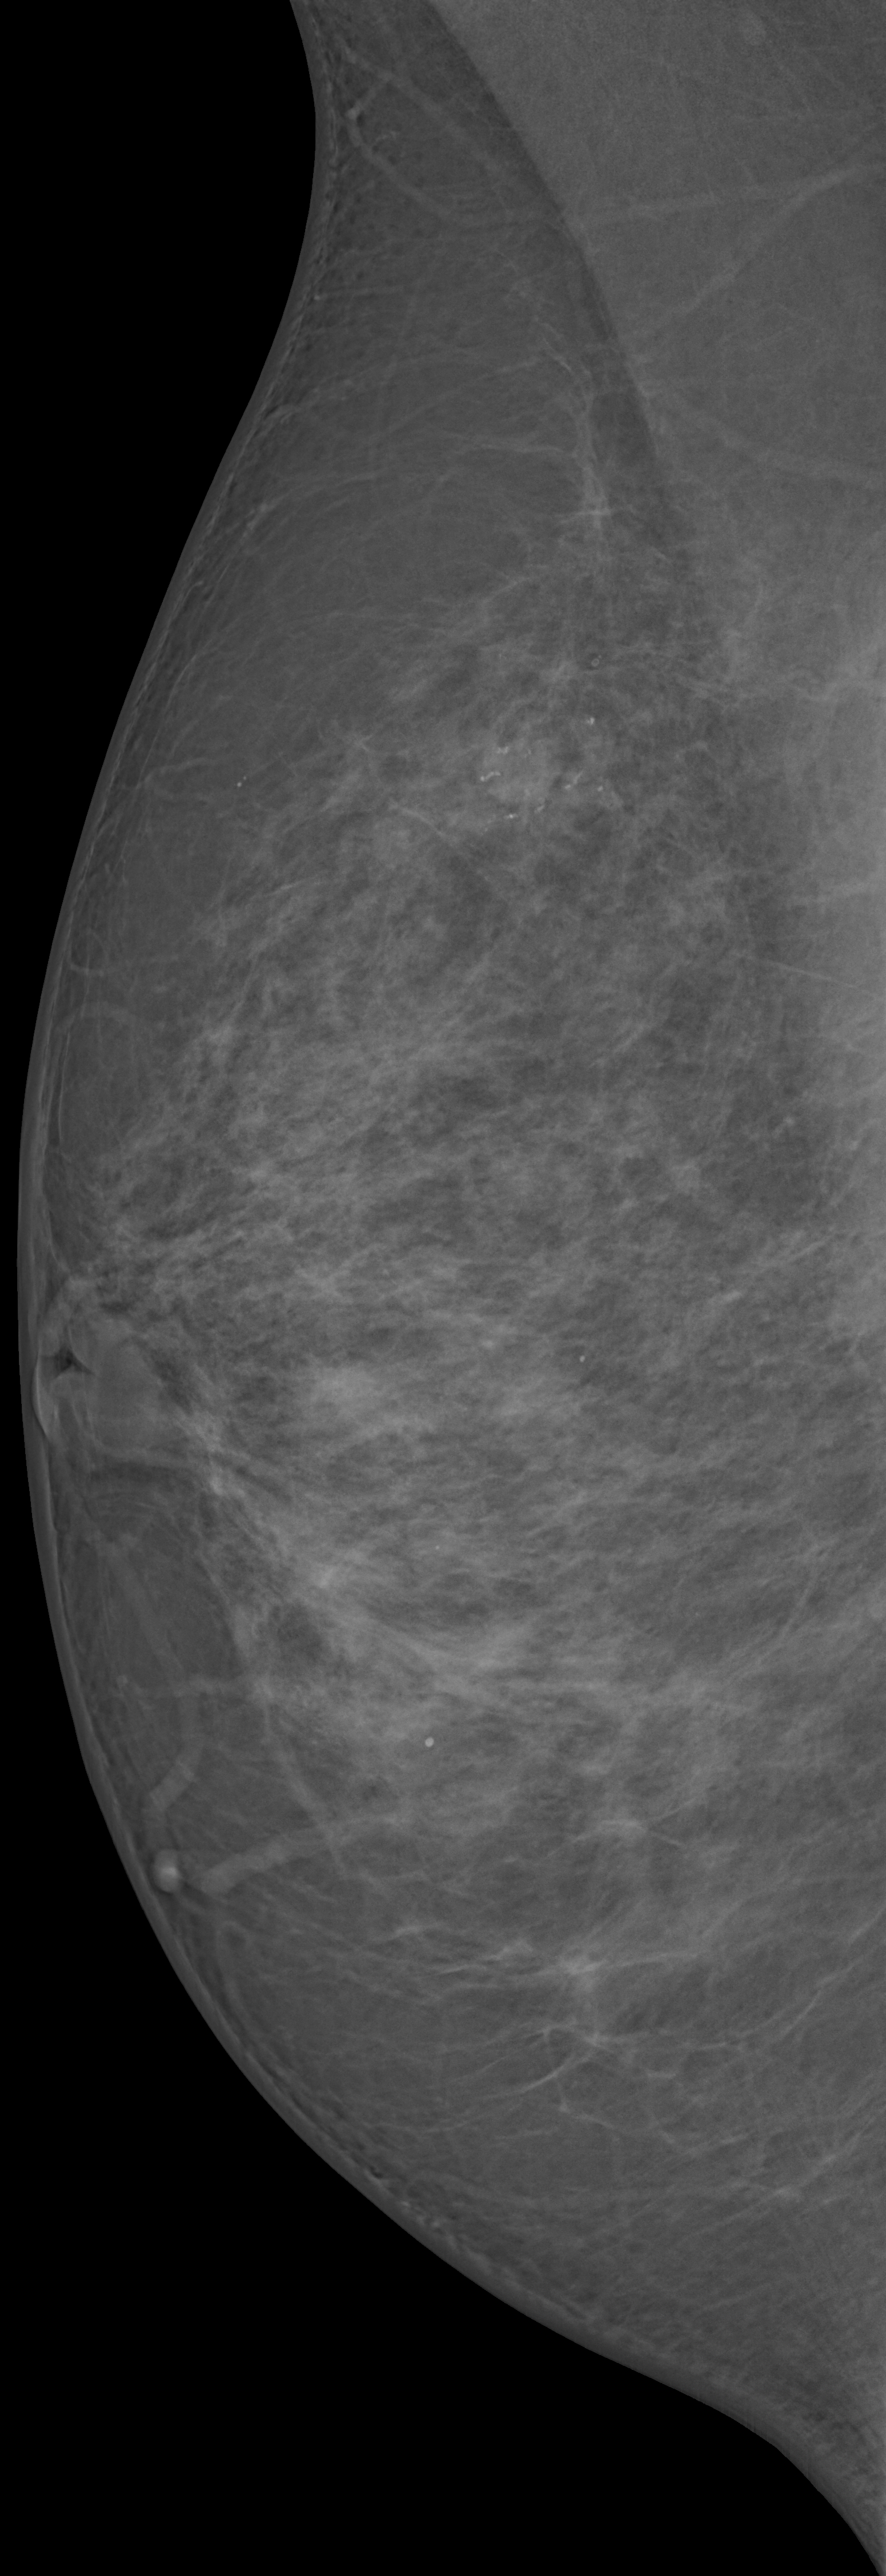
Digital mammography, right breast, MLO projection.
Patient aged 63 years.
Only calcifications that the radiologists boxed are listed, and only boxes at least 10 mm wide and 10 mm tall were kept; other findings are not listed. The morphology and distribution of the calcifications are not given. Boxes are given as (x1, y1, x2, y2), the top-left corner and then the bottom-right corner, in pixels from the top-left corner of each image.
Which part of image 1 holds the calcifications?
The radiologists marked microcalcifications in image 1: (469, 713, 619, 833).
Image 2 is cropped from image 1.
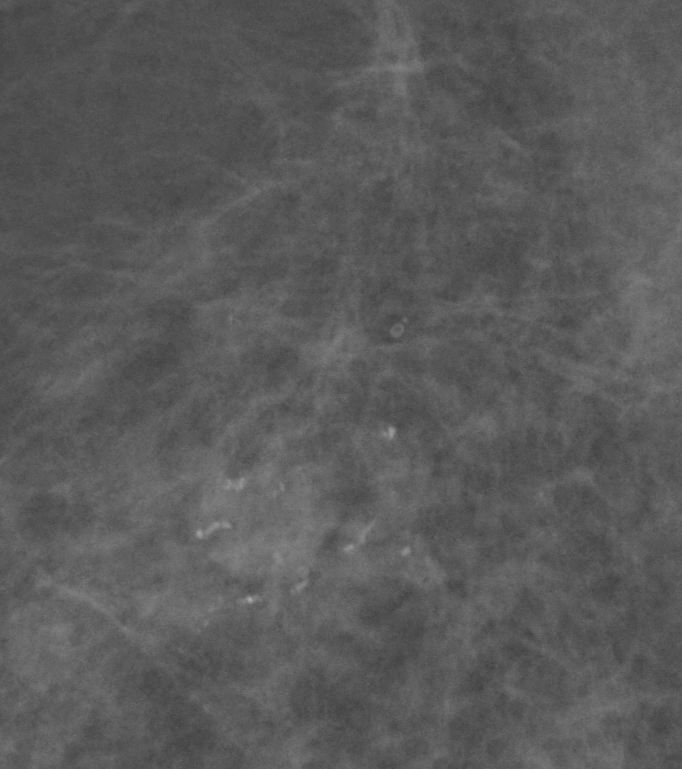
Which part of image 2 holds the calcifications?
The marked calcifications lie within (176, 418, 438, 629) in image 2.